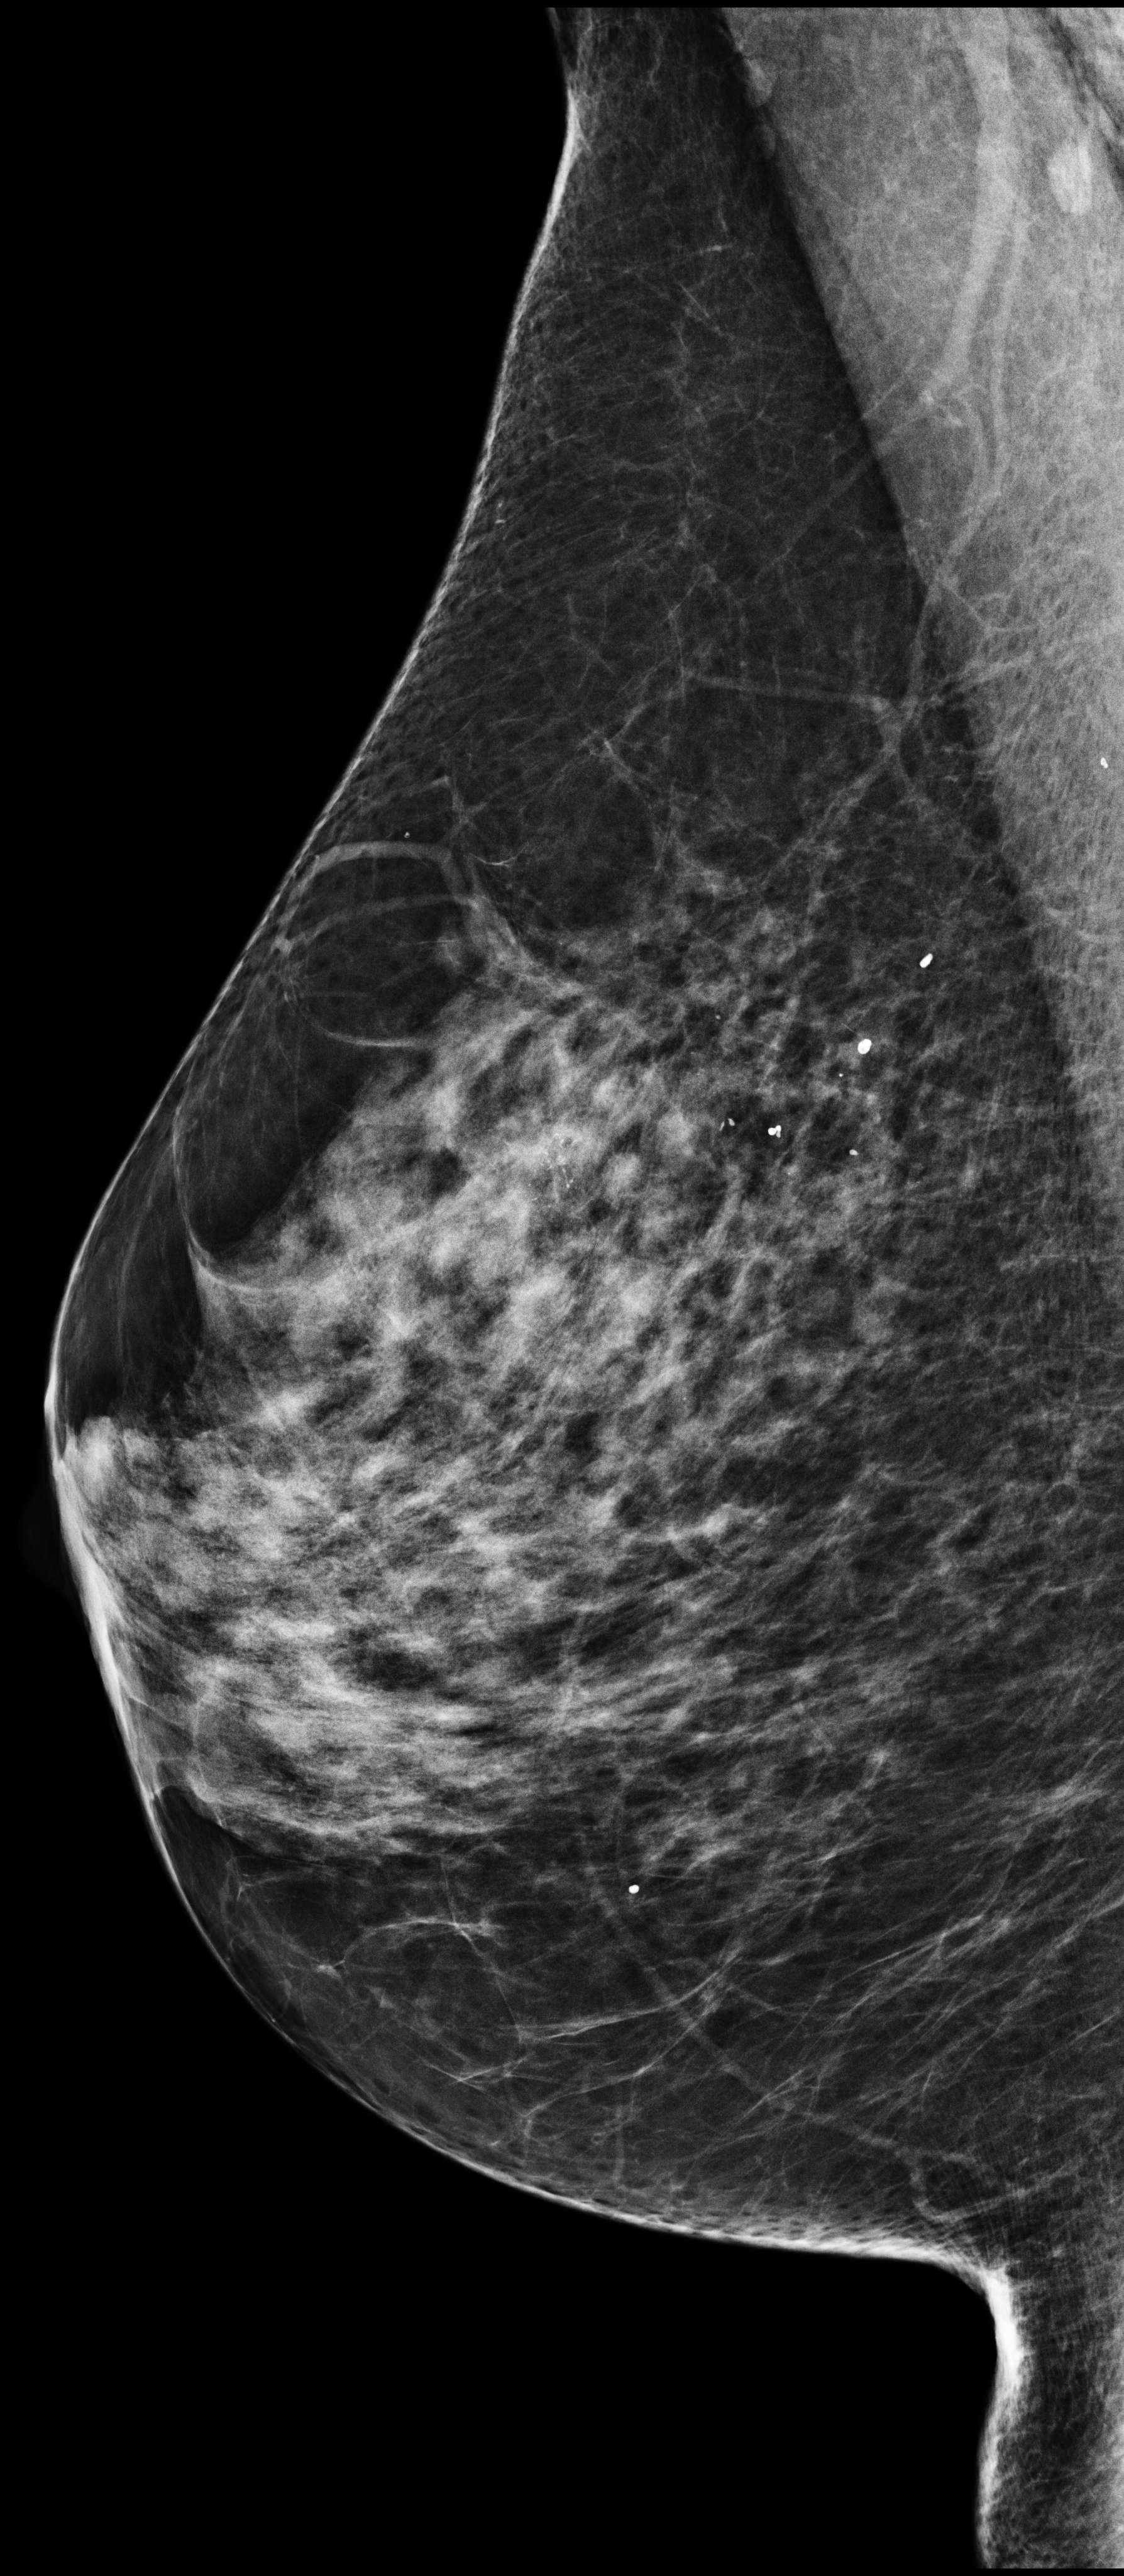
Mediolateral oblique view, right breast, digital mammogram.
Mammography unit: Hologic.
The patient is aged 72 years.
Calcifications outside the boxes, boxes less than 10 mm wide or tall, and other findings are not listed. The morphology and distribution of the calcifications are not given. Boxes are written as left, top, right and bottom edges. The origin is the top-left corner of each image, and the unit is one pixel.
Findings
Marked in image 1: calcifications, at (left=470, top=1109, right=620, bottom=1255) and (left=653, top=1030, right=798, bottom=1147).
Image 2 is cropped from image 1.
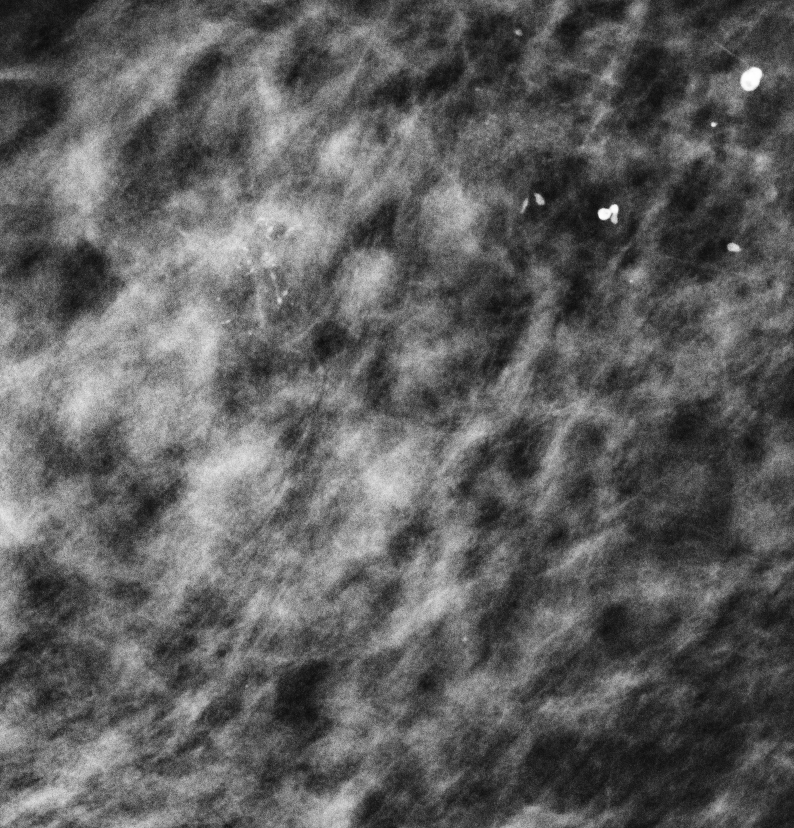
Within this crop (image 2) the boxes around the marked calcifications lie at (left=123, top=179, right=363, bottom=411) and (left=414, top=53, right=645, bottom=239).